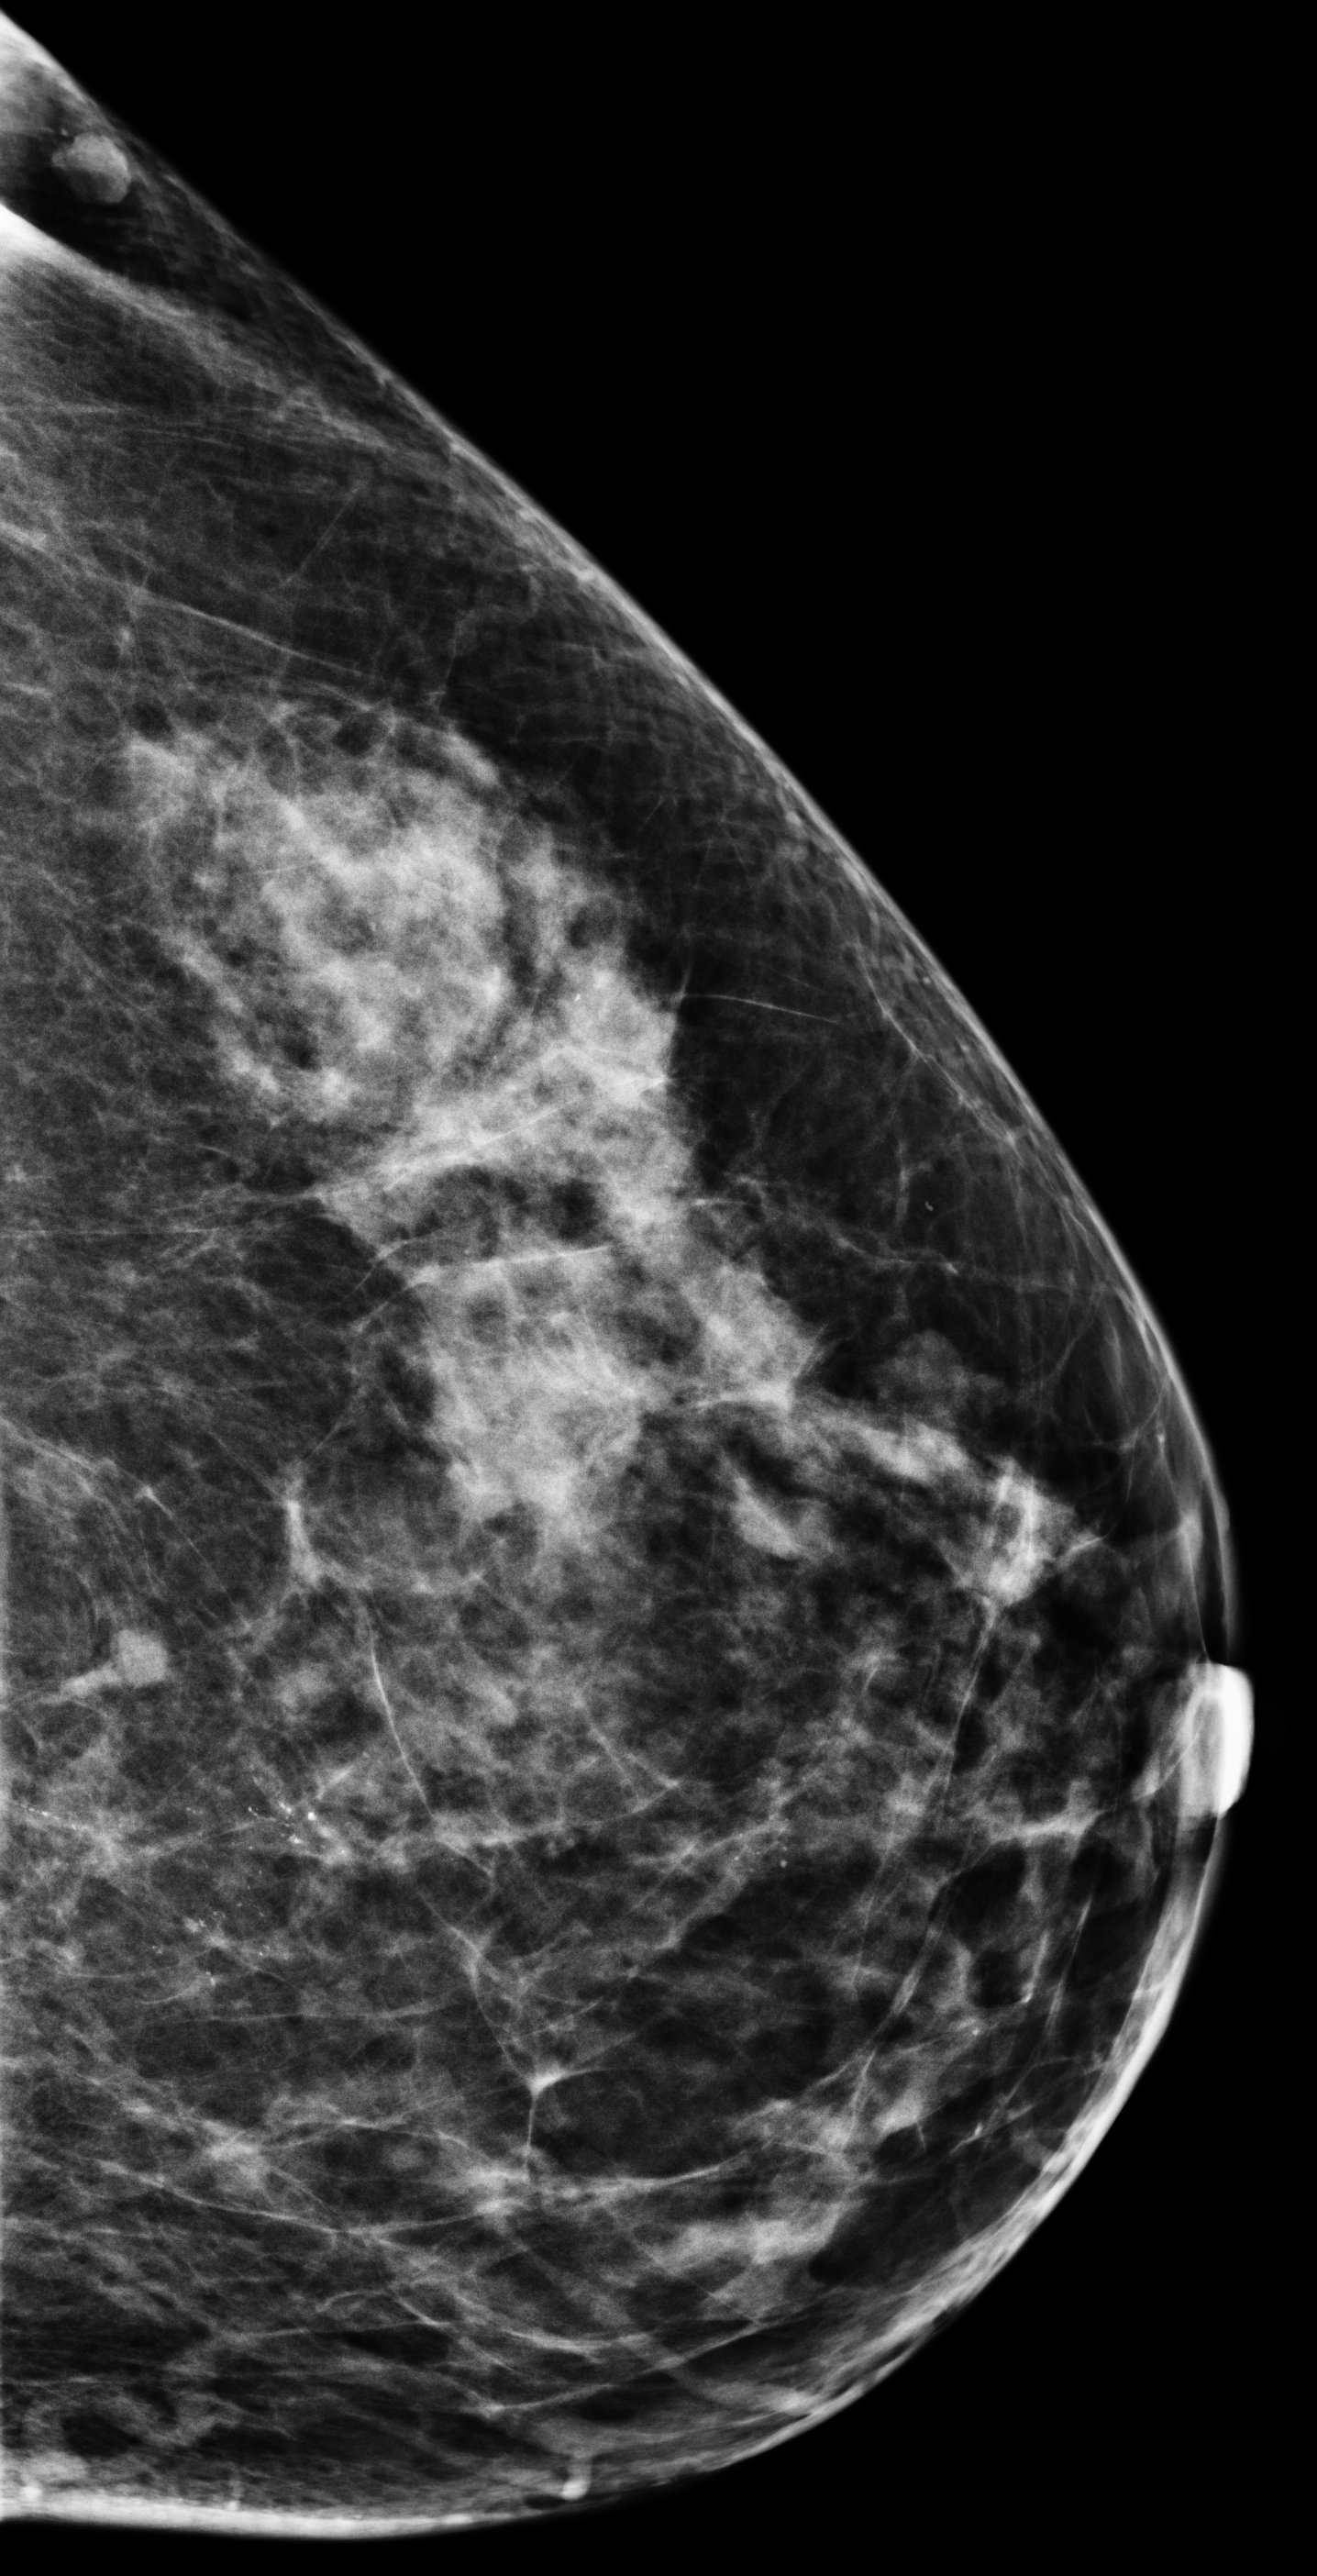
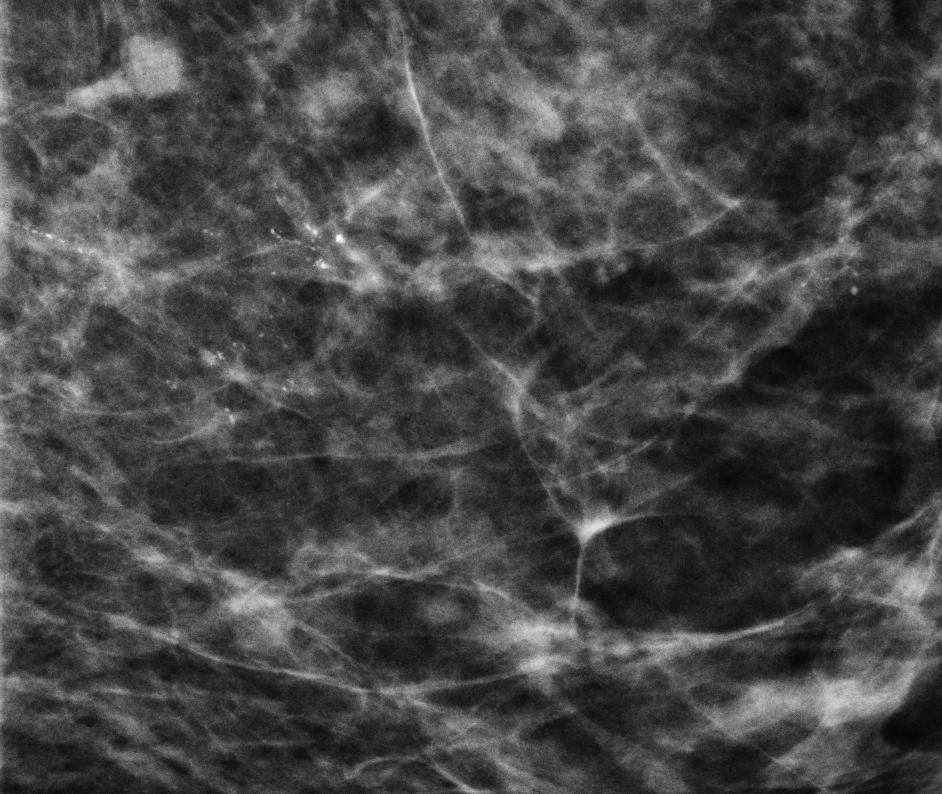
CC view, left breast, digital mammogram.
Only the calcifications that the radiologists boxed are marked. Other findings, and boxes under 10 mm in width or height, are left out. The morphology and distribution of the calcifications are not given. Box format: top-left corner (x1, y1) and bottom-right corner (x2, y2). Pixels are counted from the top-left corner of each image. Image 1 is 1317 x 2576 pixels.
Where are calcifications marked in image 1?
Marked in image 1: calcifications, at (x1=5, y1=1763, x2=376, y2=1990).
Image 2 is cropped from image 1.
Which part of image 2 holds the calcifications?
The radiologists marked calcifications in image 2: (x1=5, y1=181, x2=410, y2=428).